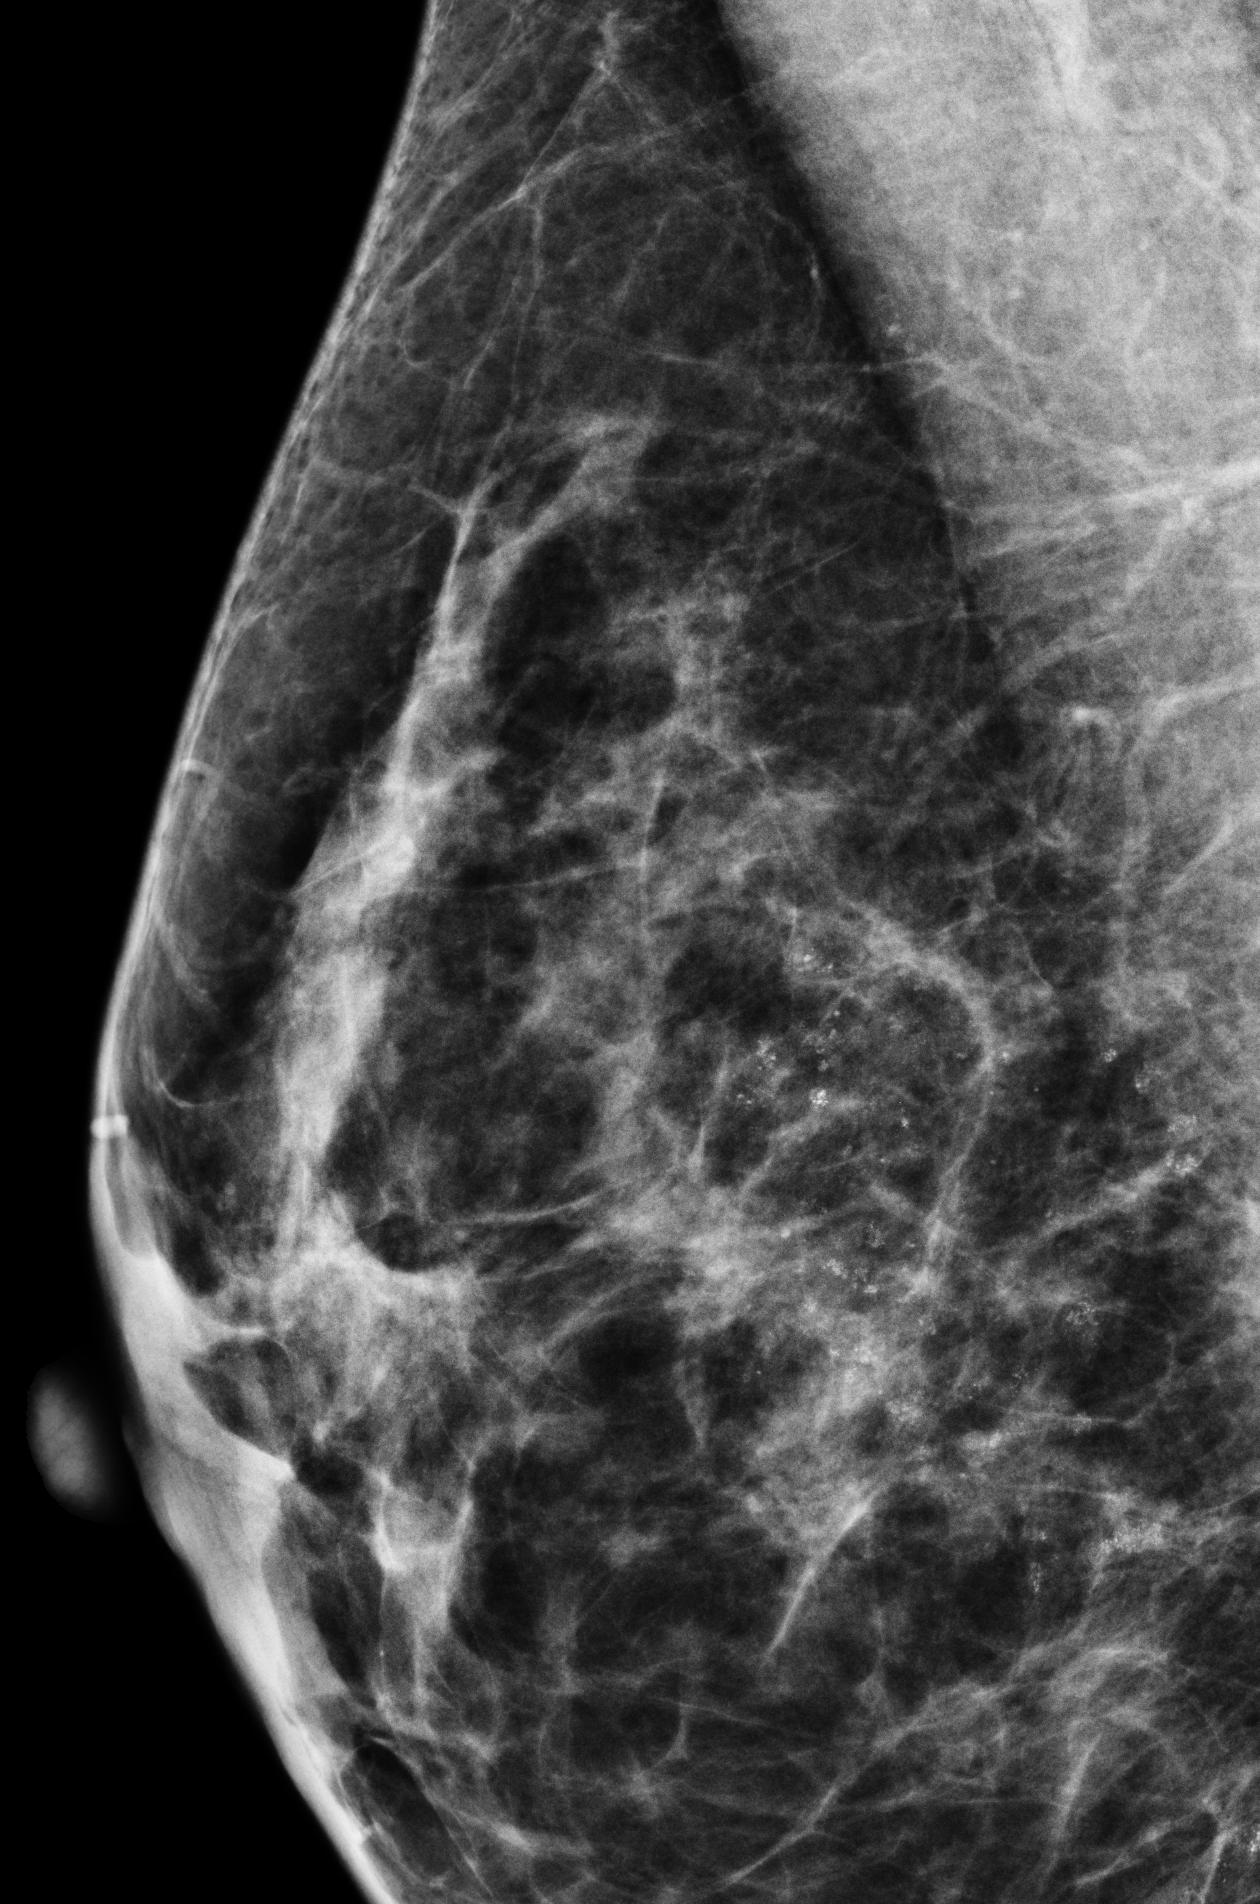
Cropped detail of a digital mammogram.
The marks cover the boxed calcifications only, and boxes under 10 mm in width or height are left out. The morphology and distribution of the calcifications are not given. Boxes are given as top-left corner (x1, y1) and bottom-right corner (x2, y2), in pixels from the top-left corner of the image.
The radiologists marked microcalcifications: (x1=680, y1=857, x2=1226, y2=1485) and (x1=1087, y1=1705, x2=1260, y2=1895).